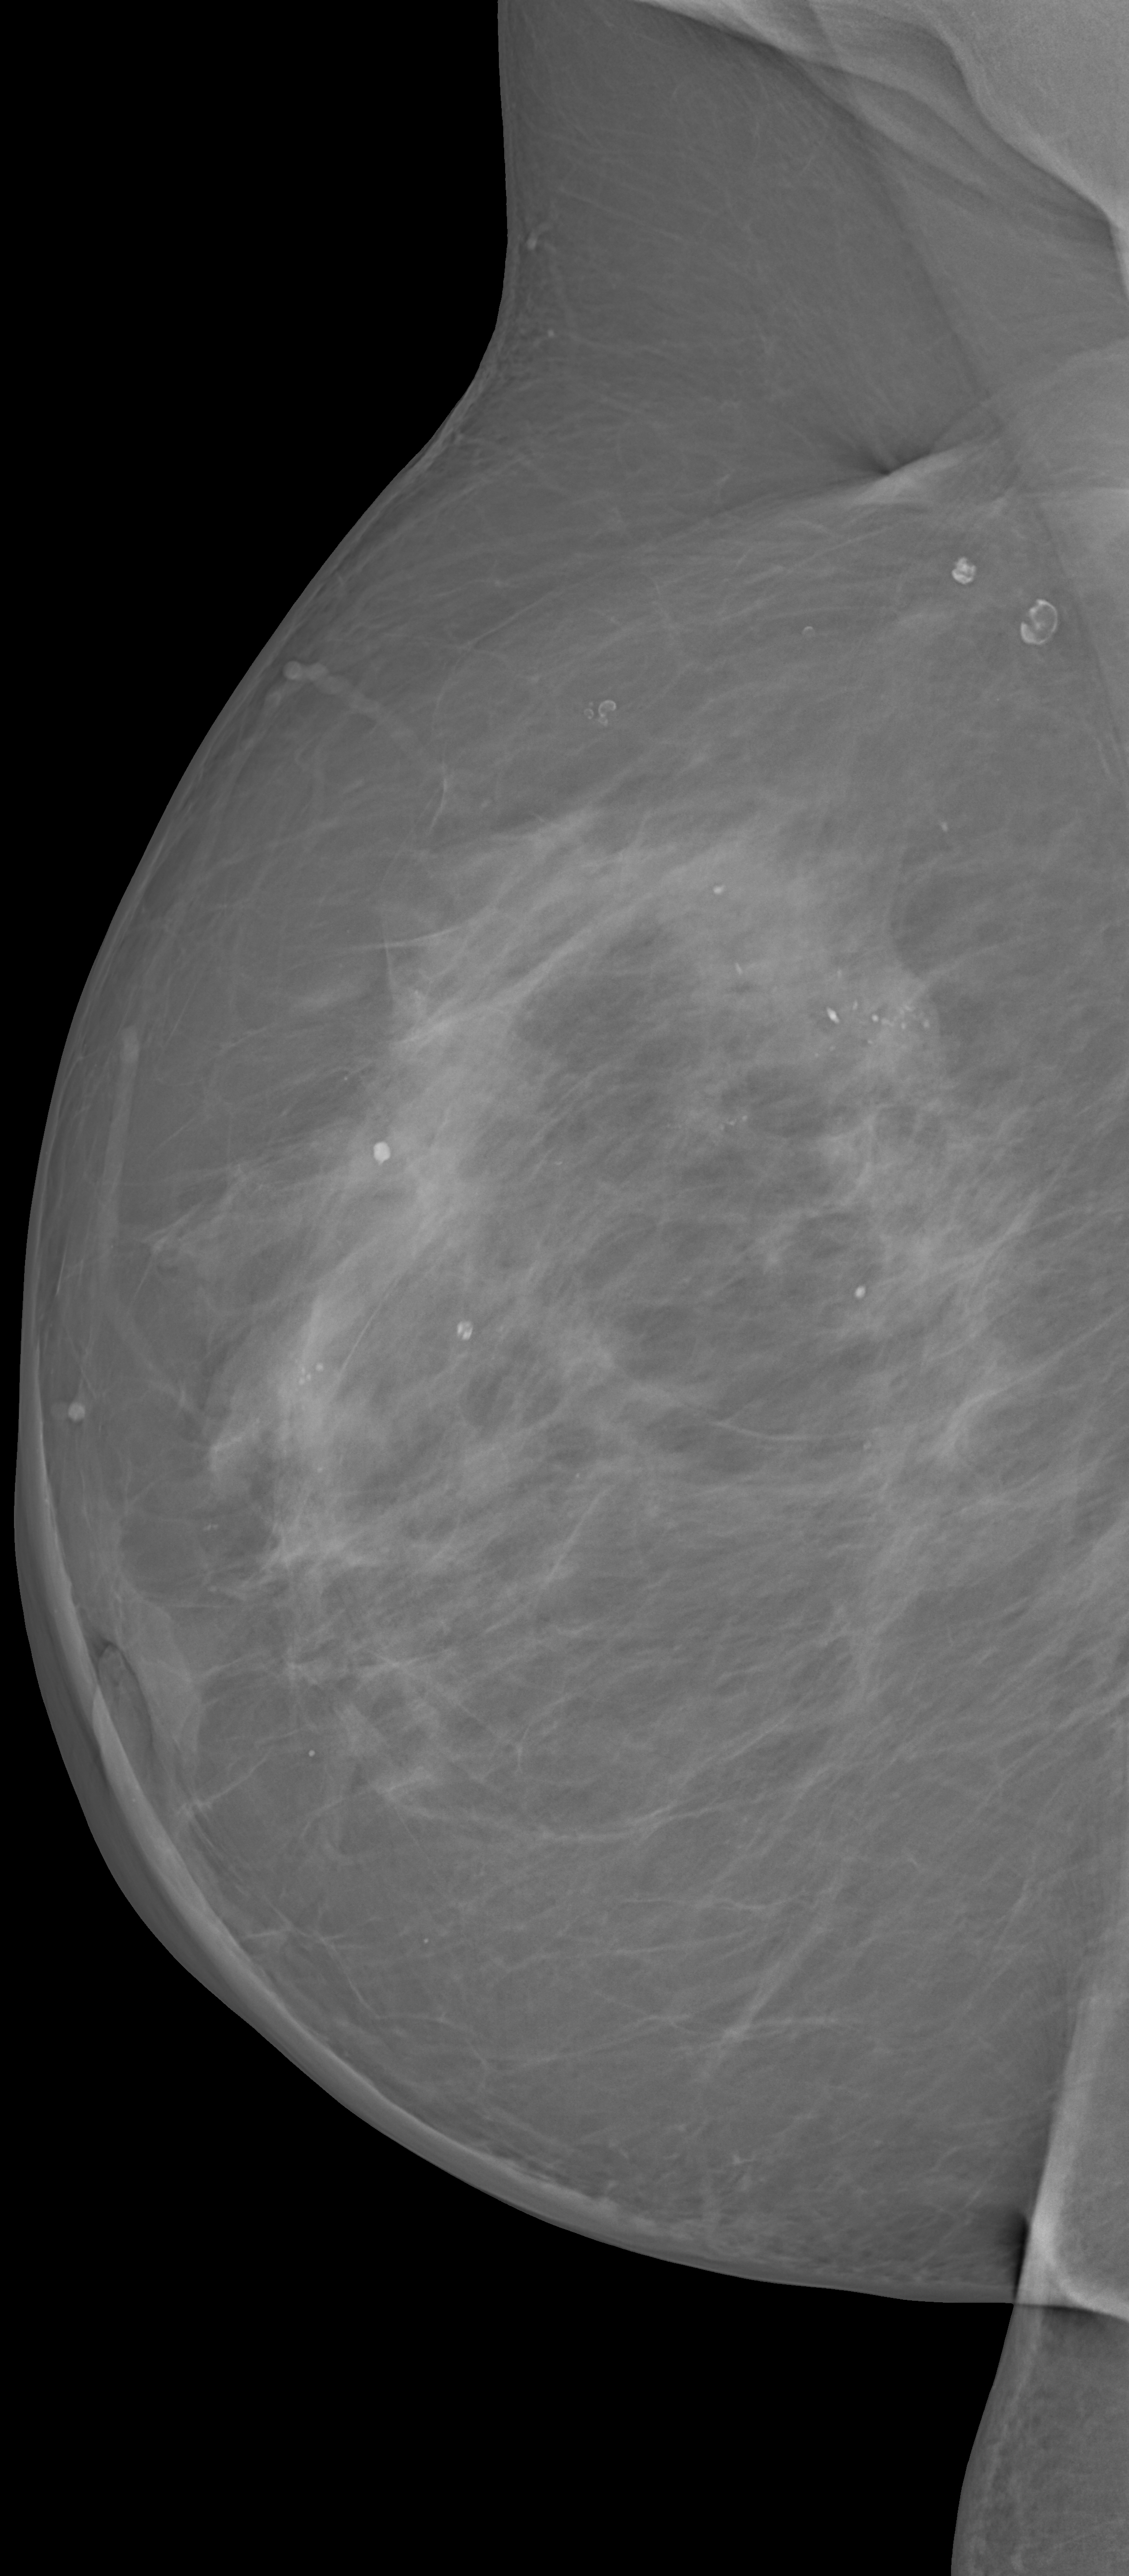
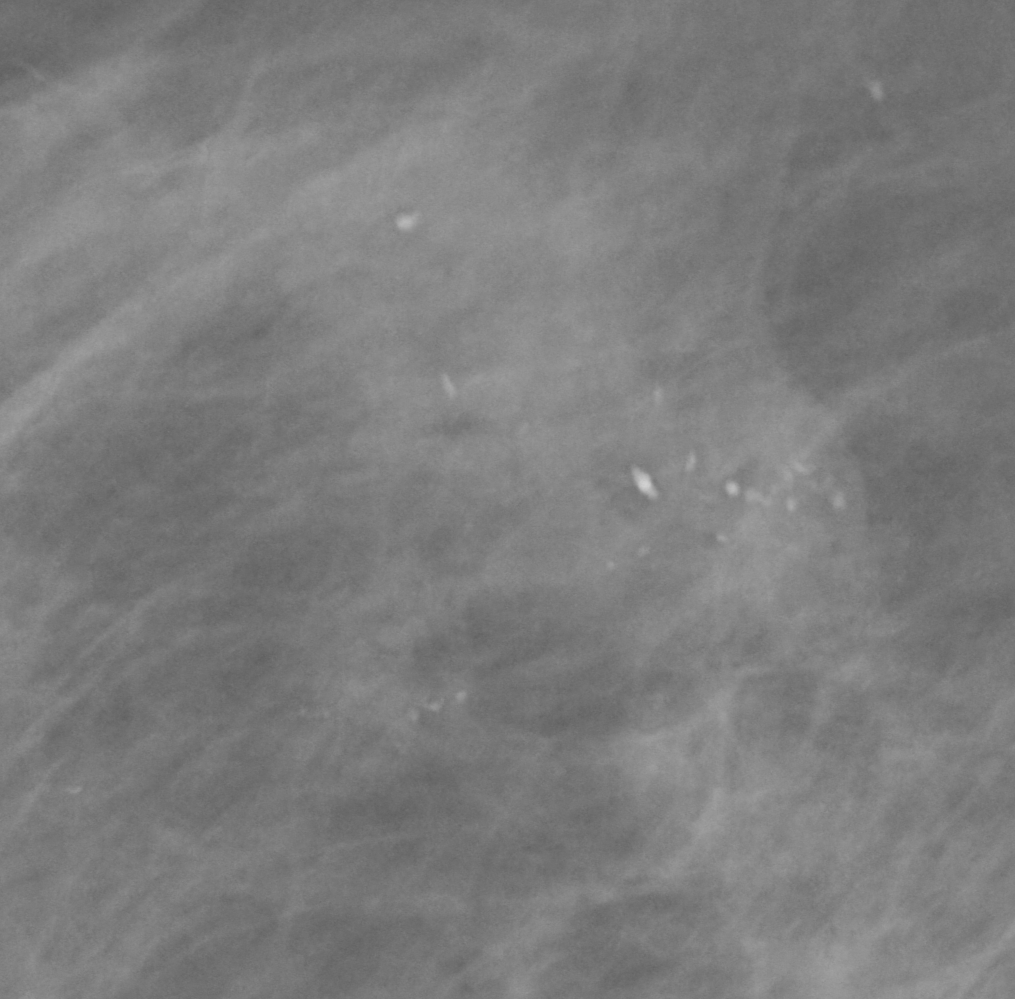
This is the mediolateral oblique (MLO) view of the right breast.
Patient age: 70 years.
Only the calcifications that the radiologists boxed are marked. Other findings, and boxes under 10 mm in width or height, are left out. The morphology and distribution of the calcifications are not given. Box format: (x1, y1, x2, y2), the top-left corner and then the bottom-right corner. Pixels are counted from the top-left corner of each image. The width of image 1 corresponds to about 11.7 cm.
In image 1, one box marks microcalcifications, at (704, 978, 957, 1148).
The box measures about 26 x 18 mm (width x height).
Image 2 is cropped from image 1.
The marked calcifications lie within (377, 405, 902, 758) in image 2.